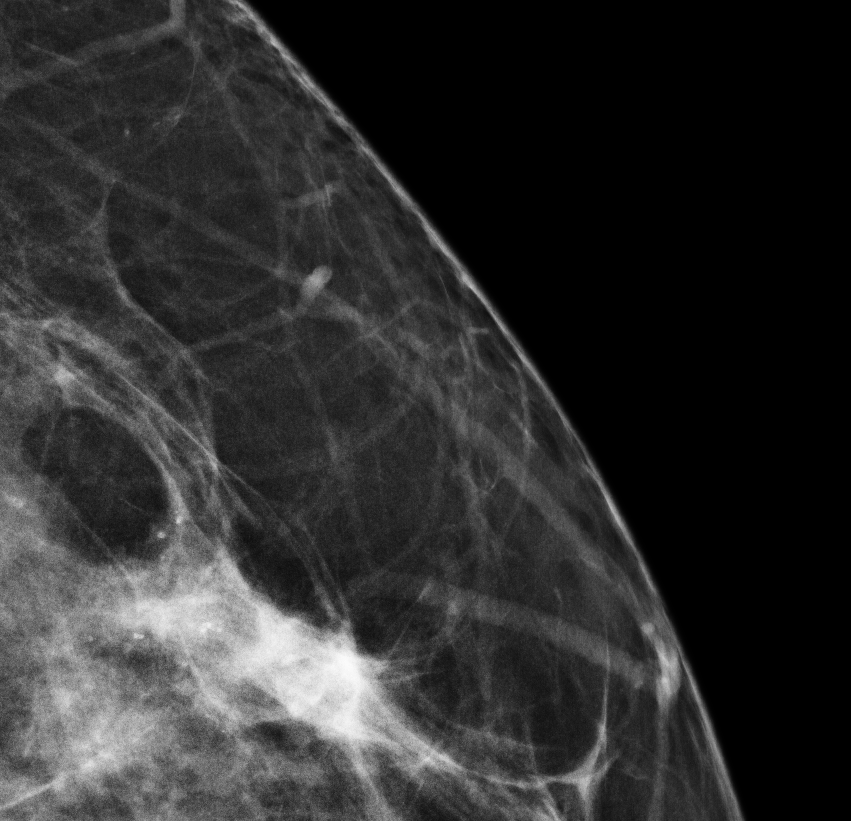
Part of a mammogram, cropped from the full view.
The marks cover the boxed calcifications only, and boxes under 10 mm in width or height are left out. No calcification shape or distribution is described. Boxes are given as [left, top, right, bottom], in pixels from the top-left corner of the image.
Calcifications are marked (one box): [44, 487, 293, 717].